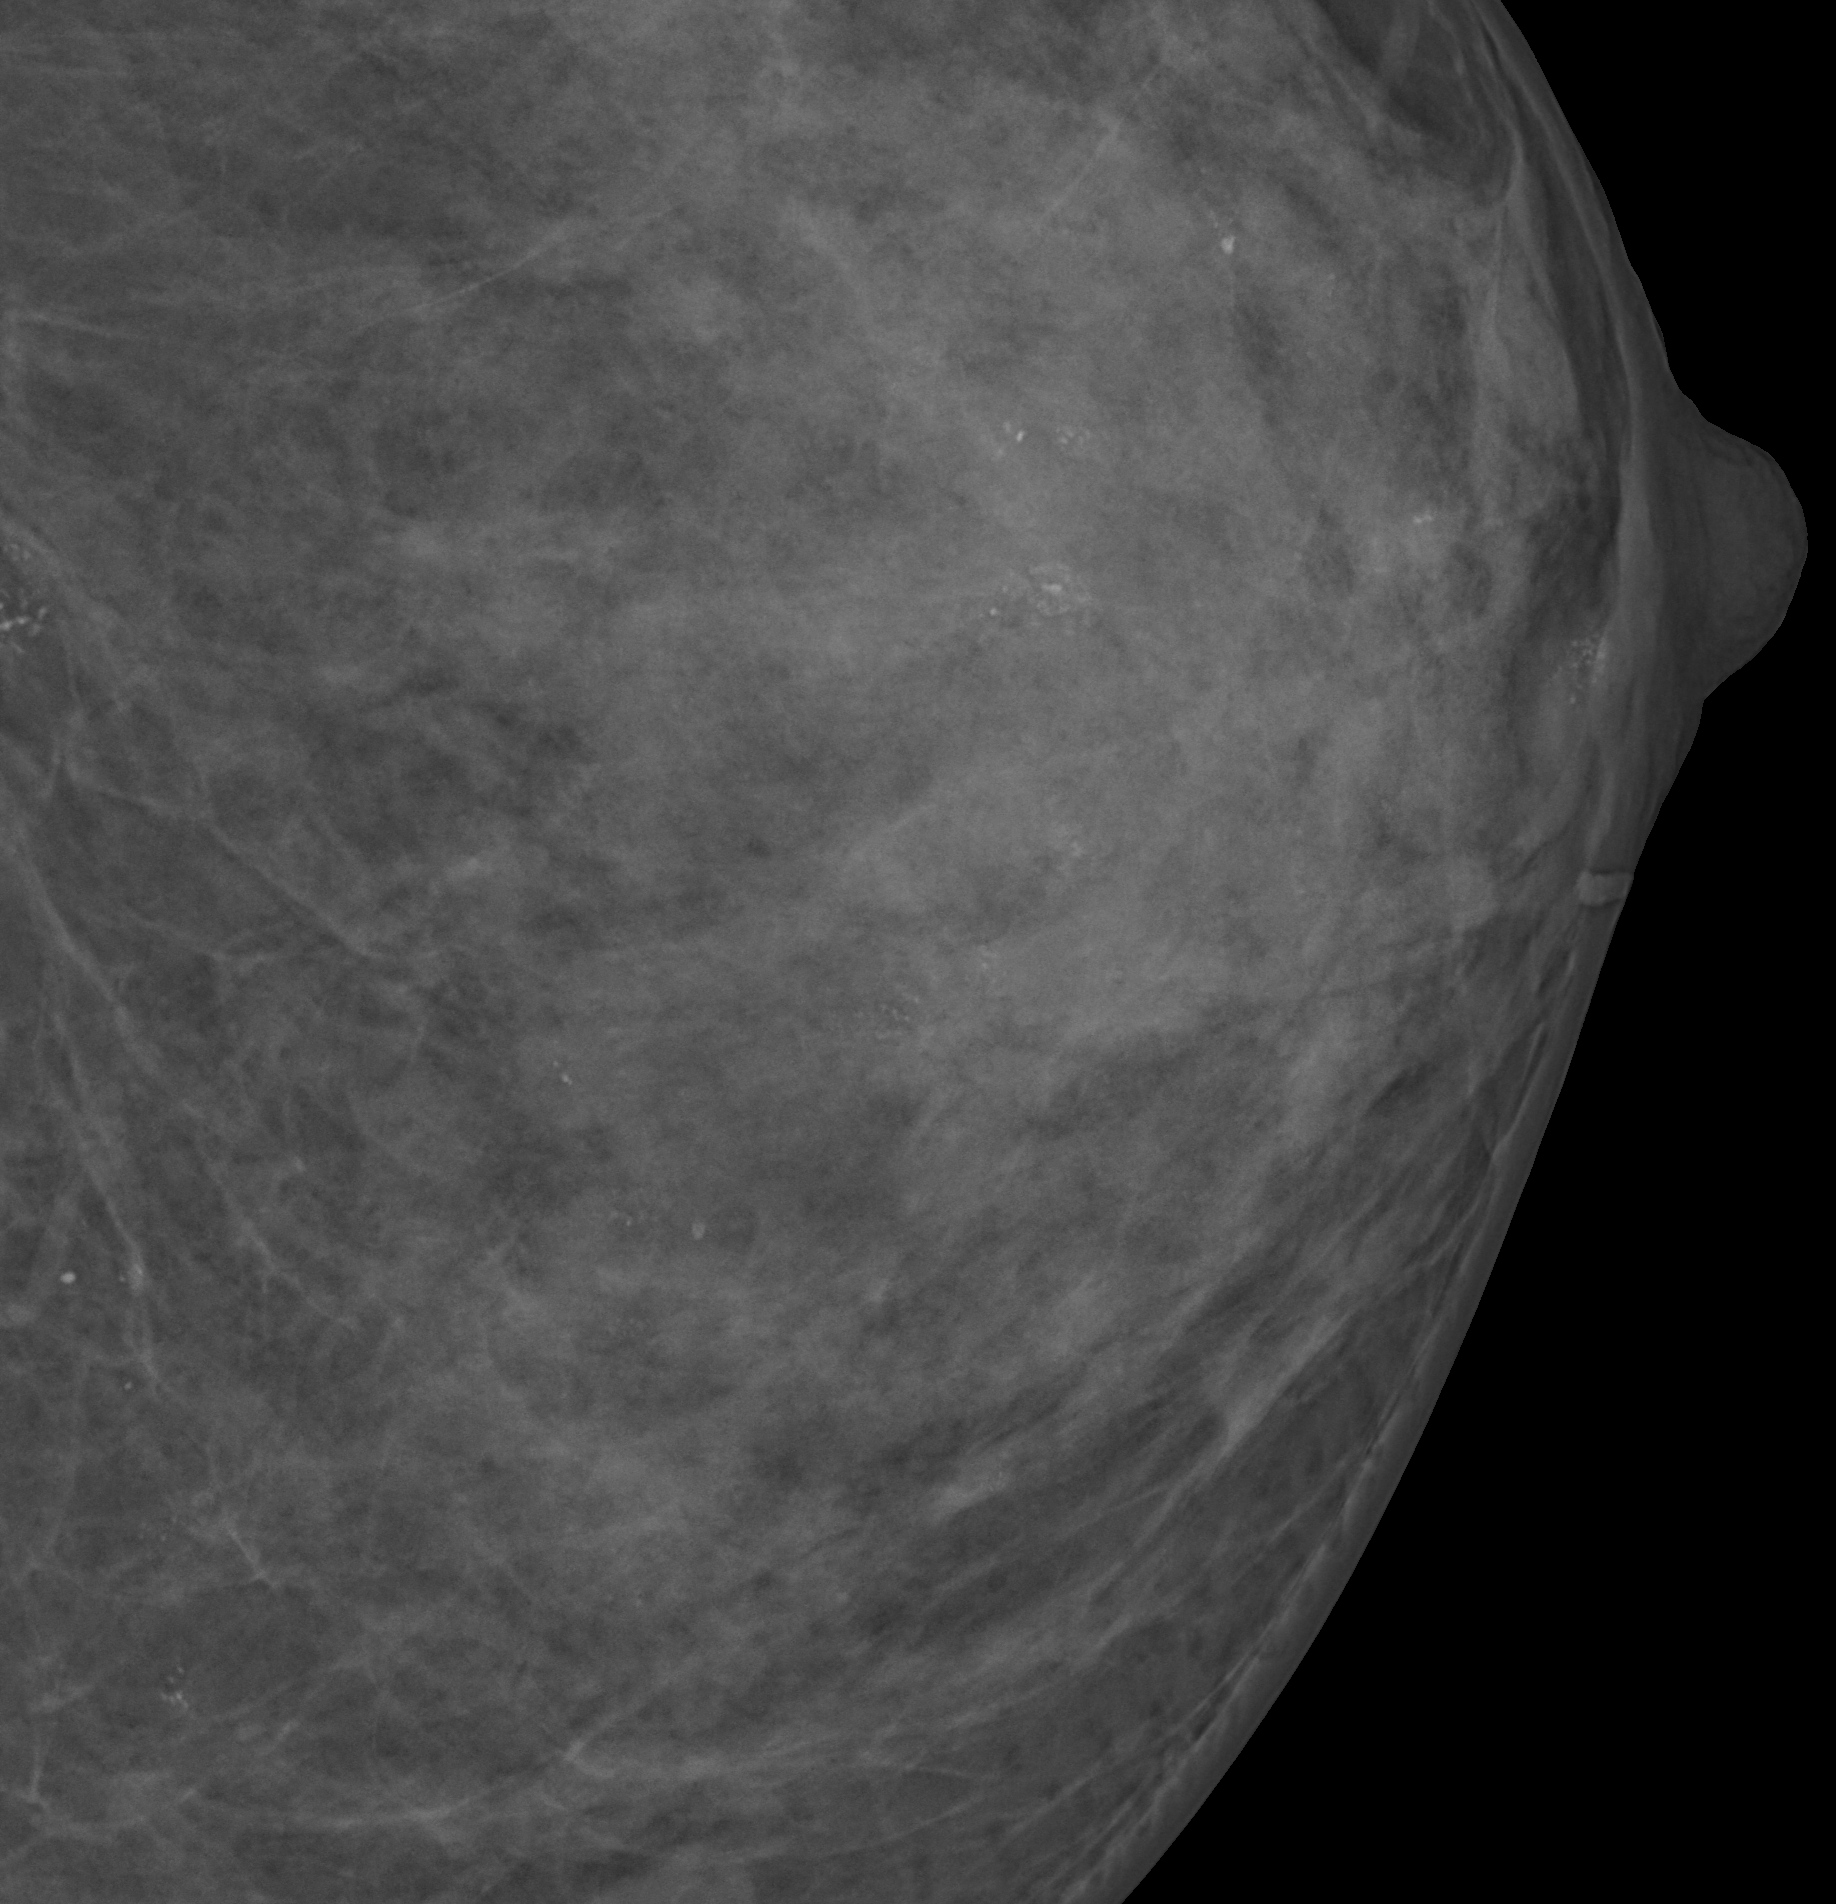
Cropped detail of a digital mammogram.
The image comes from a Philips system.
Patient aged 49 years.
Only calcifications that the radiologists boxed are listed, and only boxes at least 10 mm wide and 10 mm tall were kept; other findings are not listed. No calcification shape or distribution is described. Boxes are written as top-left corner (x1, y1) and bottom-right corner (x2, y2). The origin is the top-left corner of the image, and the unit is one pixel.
The radiologists marked calcifications: {"x1": 511, "y1": 183, "x2": 1613, "y2": 1311}.